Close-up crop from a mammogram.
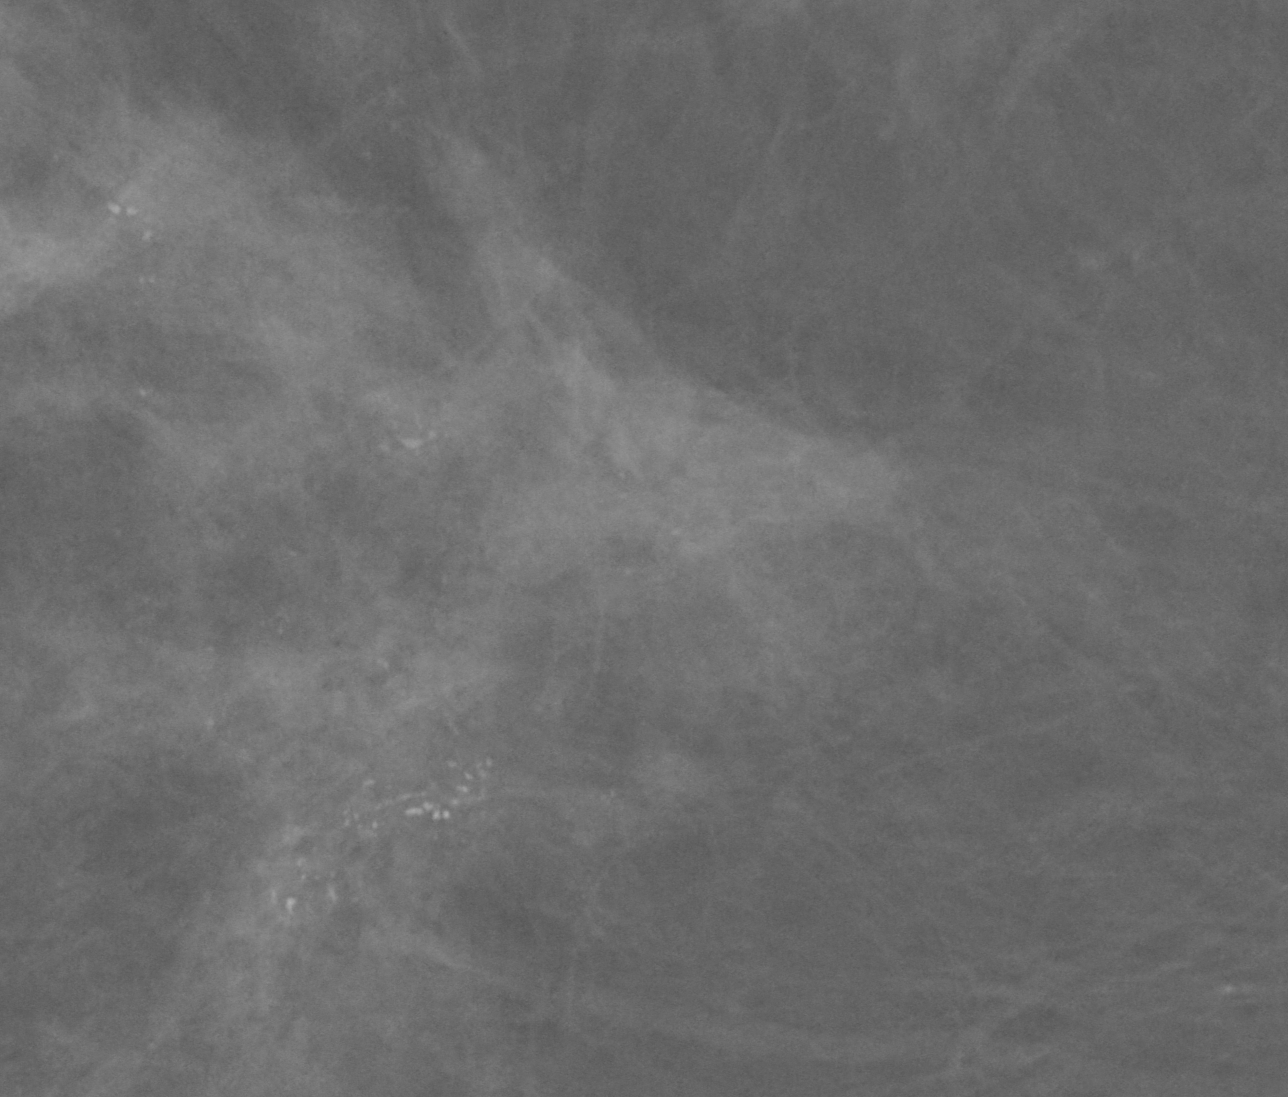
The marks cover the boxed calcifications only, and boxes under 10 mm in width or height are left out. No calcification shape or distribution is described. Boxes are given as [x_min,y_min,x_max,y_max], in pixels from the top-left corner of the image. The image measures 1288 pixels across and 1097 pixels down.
Marked: microcalcifications, at [206,764,506,972].